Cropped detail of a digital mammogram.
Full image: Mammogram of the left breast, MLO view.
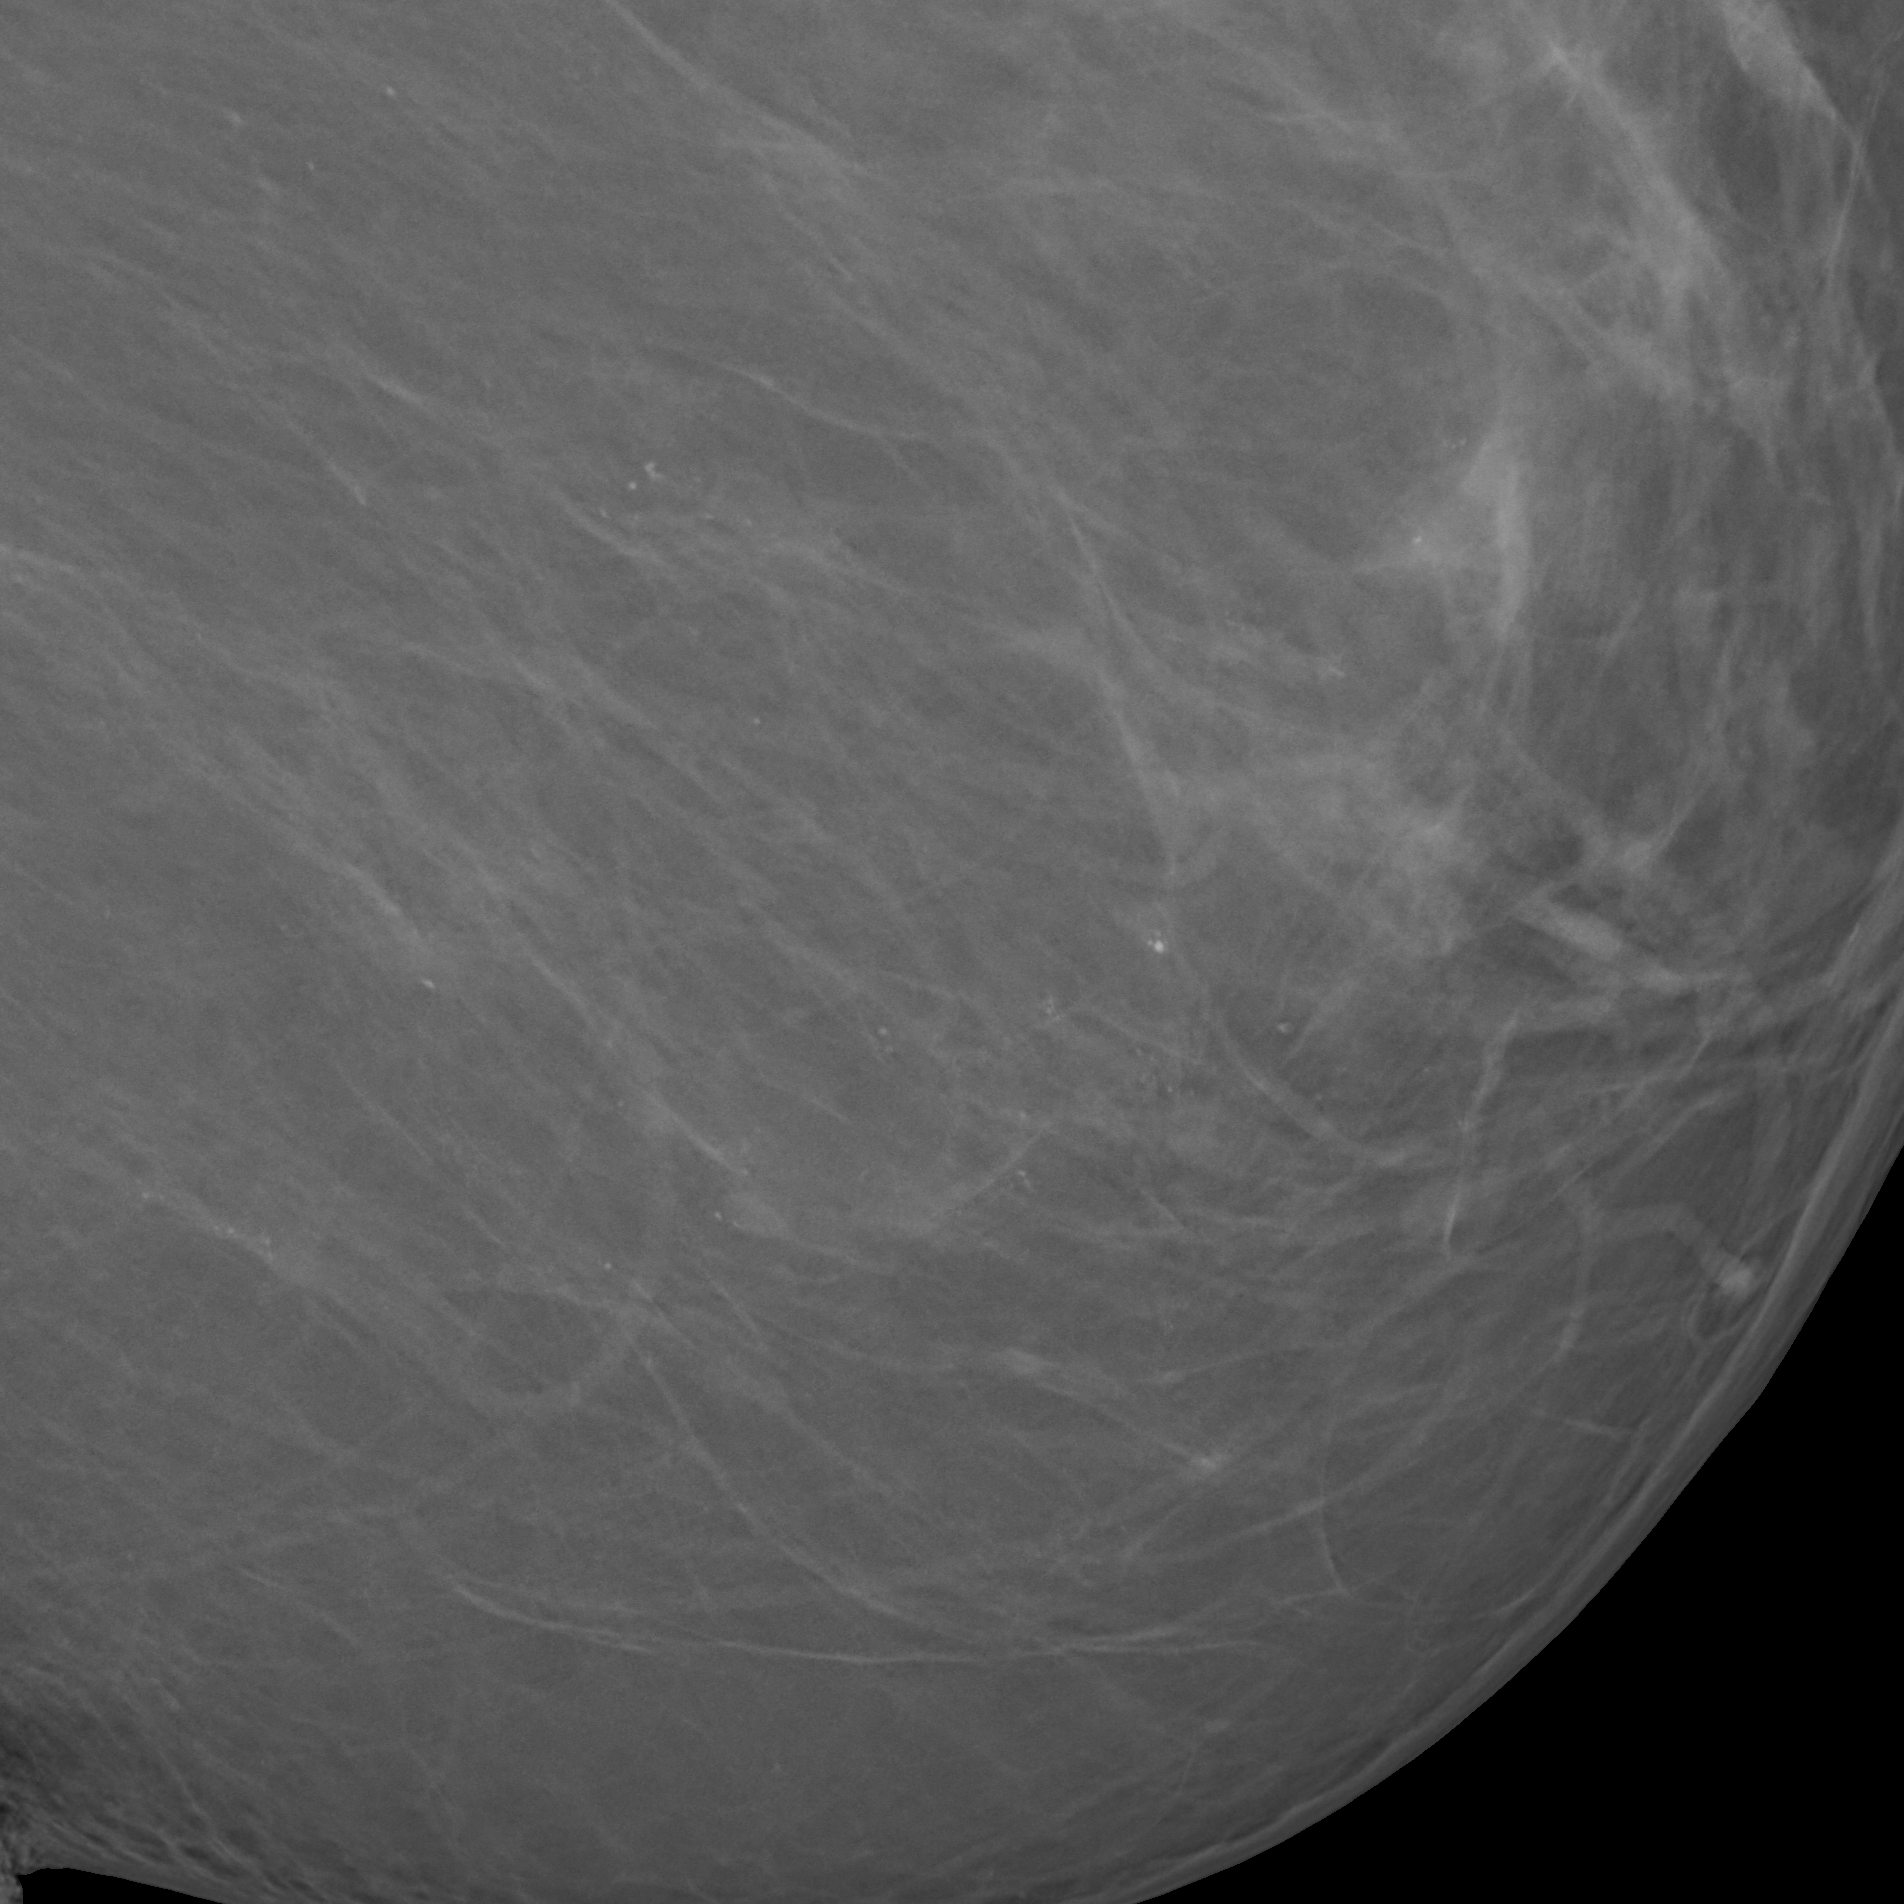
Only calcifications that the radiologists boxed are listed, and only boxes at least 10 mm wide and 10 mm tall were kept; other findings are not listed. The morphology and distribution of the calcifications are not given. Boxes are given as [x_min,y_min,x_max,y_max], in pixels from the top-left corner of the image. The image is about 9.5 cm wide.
The radiologists marked microcalcifications: [88,454,1442,1311].
The box measures about 68 x 43 mm (width x height).